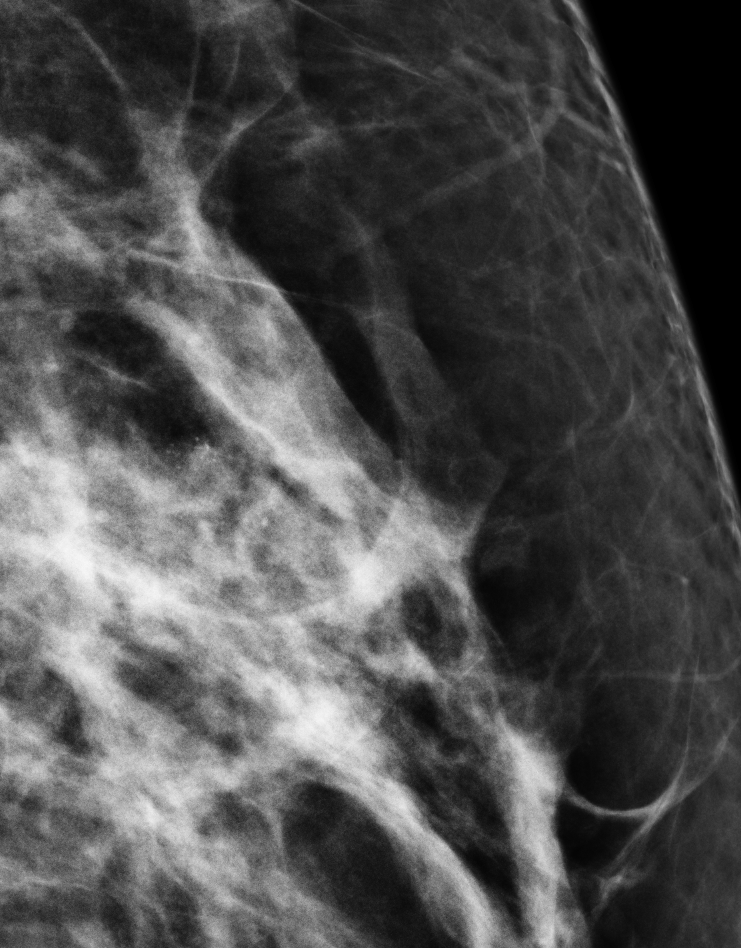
This image is cropped from a mammogram.
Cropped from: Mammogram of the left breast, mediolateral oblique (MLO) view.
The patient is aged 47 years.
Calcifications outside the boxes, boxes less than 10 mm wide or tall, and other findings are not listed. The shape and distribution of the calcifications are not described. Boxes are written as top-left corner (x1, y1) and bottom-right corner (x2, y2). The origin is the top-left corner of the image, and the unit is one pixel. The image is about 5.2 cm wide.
In the image, one box marks microcalcifications, at {"x1": 147, "y1": 387, "x2": 318, "y2": 556}.
Size of the box: about 12 x 12 mm (width x height).